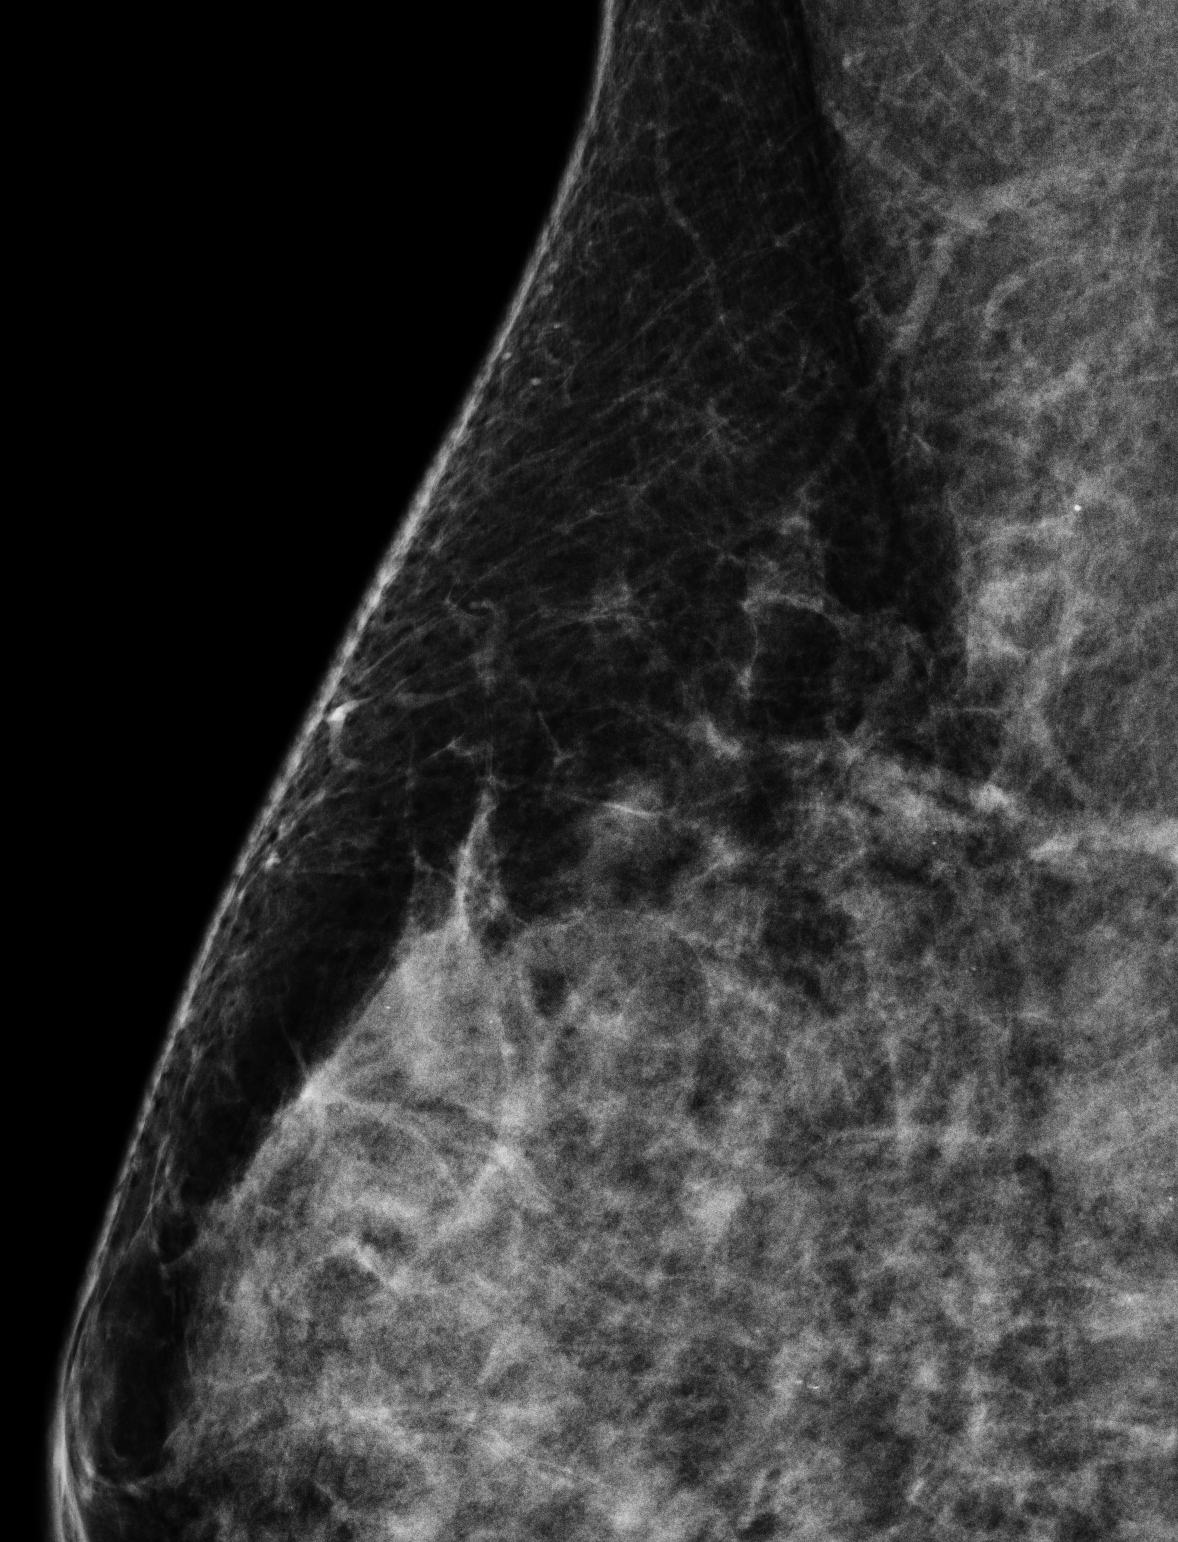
This image is cropped from a mammogram.
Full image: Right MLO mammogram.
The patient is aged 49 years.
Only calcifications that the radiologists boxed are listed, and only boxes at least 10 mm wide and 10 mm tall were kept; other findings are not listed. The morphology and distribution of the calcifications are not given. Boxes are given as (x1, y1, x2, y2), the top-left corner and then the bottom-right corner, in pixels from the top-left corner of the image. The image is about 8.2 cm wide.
In the image, one box marks calcifications, at (670, 690, 1018, 969).
Size of the box: about 24 x 20 mm (width x height).